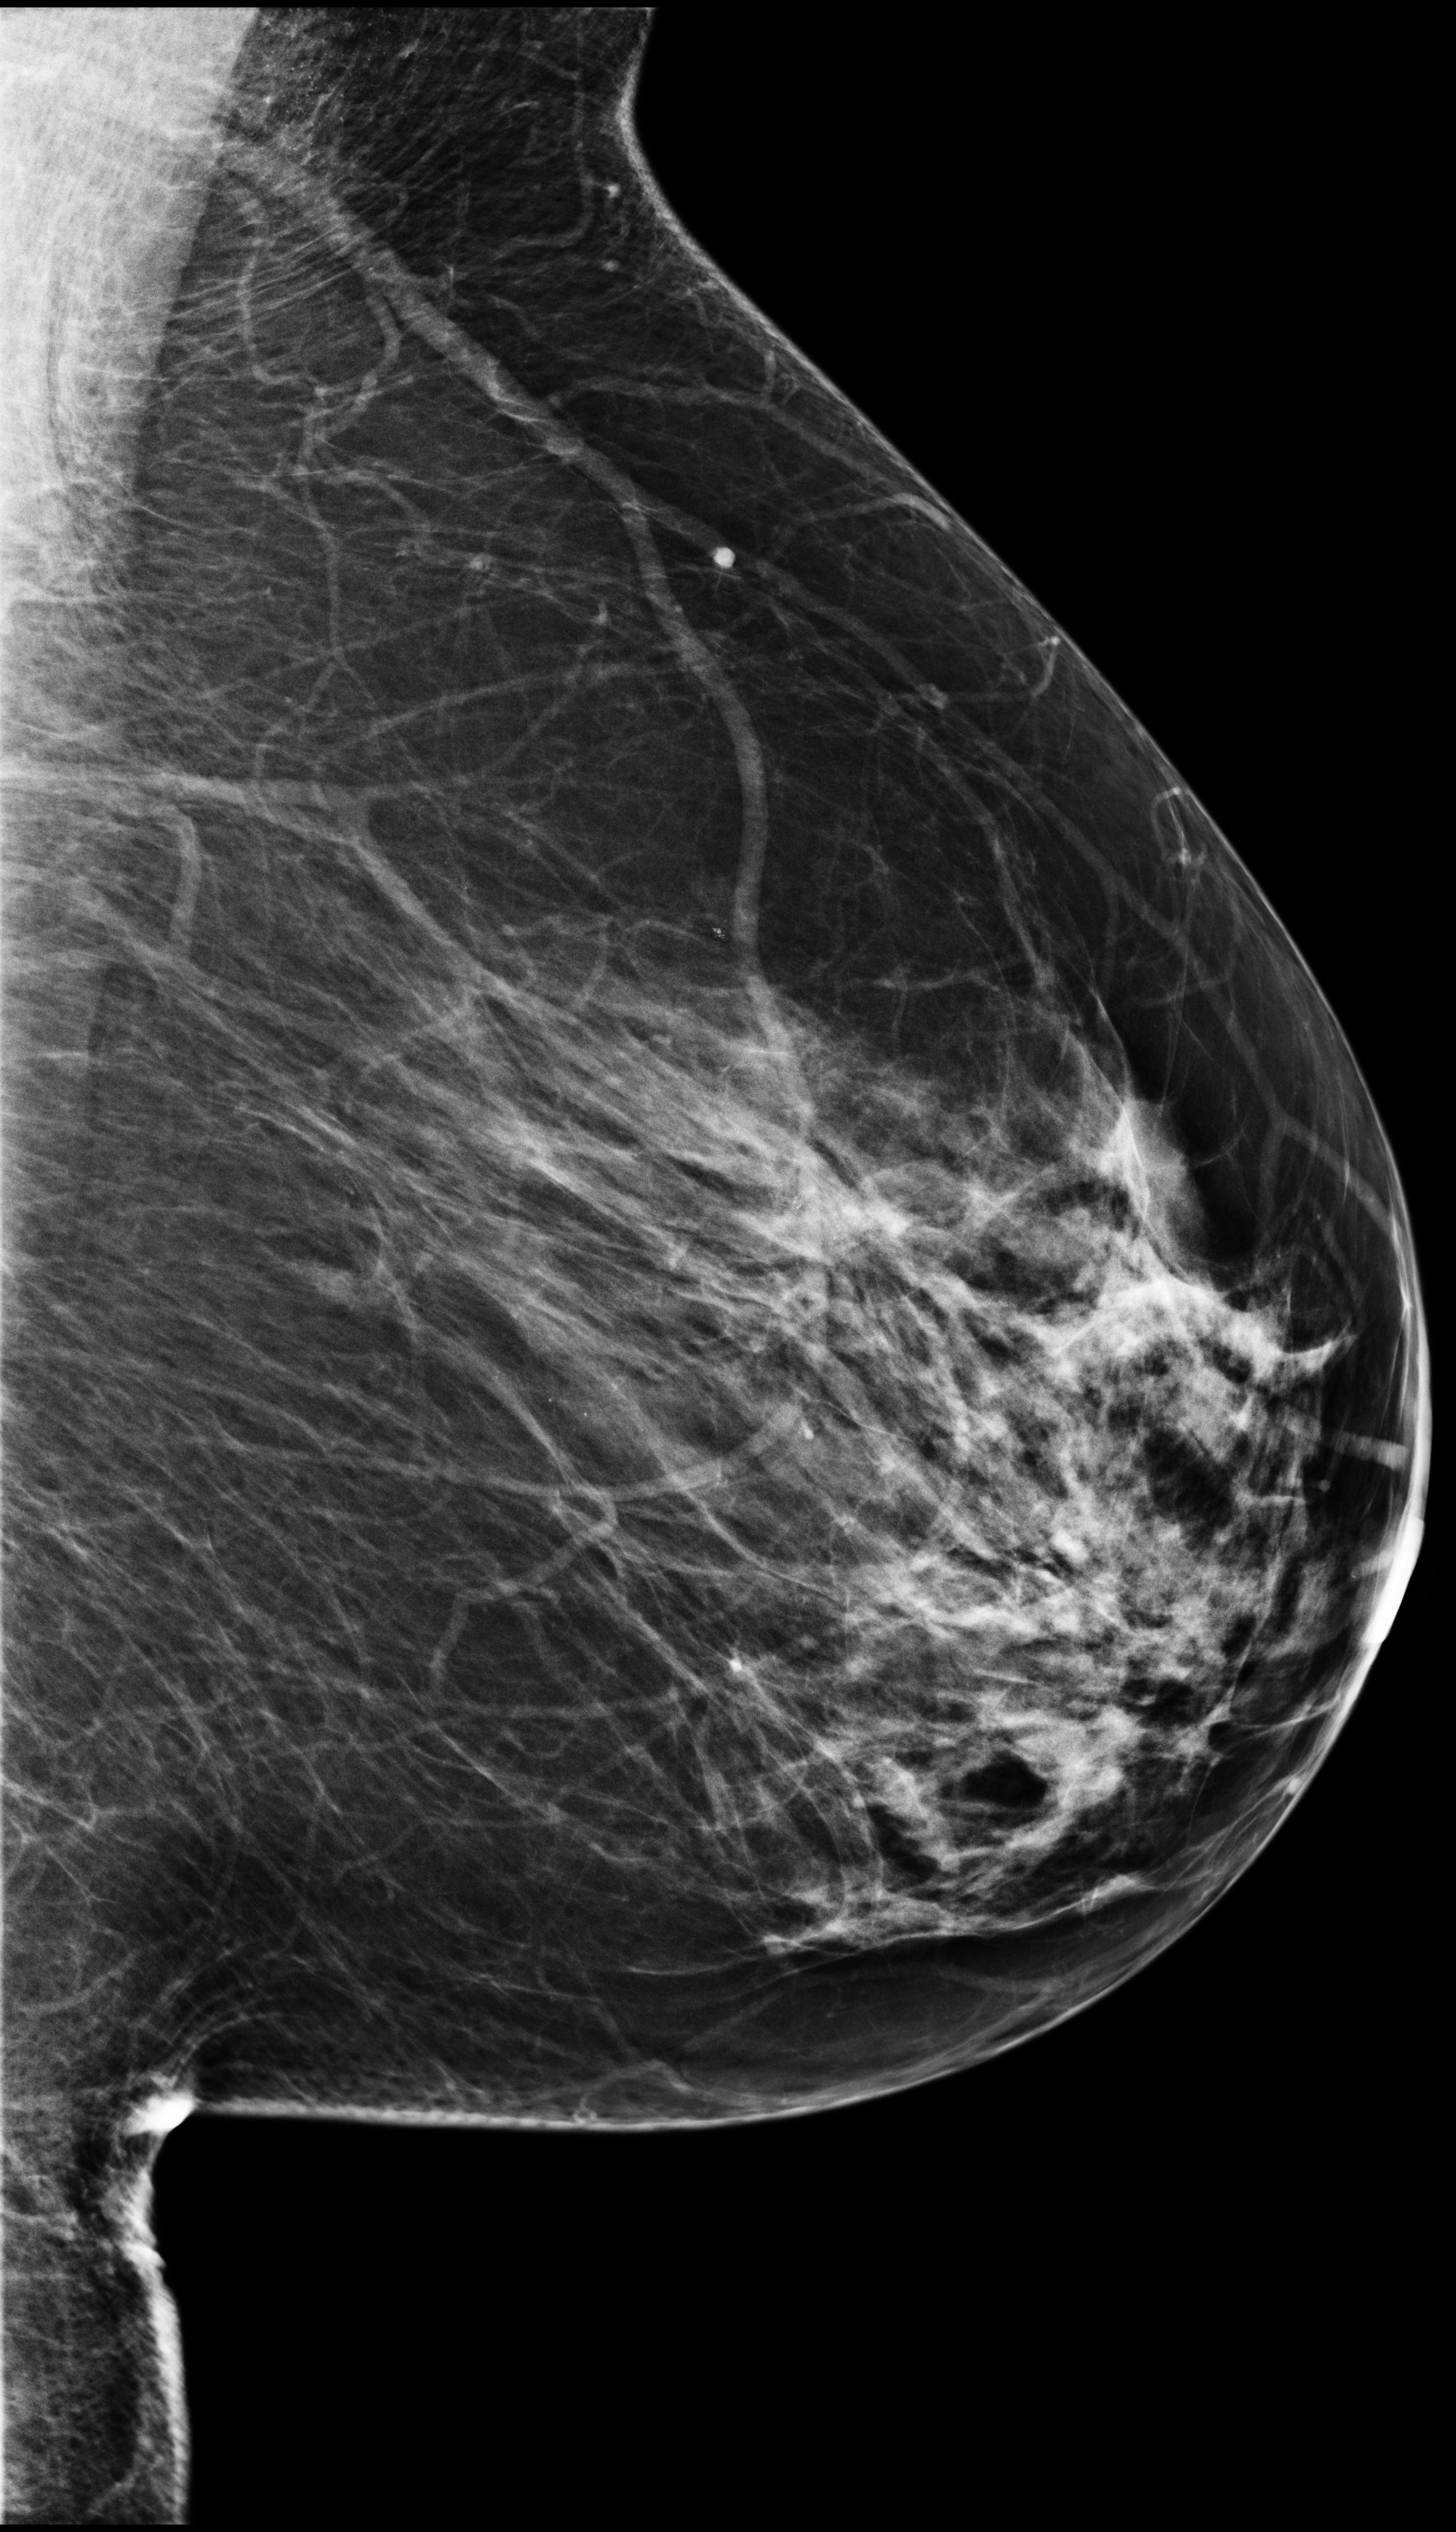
Examination: mammography. Left breast, MLO view.
Acquired on a Hologic unit.
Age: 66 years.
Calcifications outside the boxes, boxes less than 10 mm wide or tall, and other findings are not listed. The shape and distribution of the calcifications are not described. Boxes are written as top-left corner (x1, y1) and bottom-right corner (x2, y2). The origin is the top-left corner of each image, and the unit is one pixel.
Marked microcalcifications in image 1: (x1=452, y1=1337, x2=622, y2=1449); (x1=750, y1=1142, x2=891, y2=1262)
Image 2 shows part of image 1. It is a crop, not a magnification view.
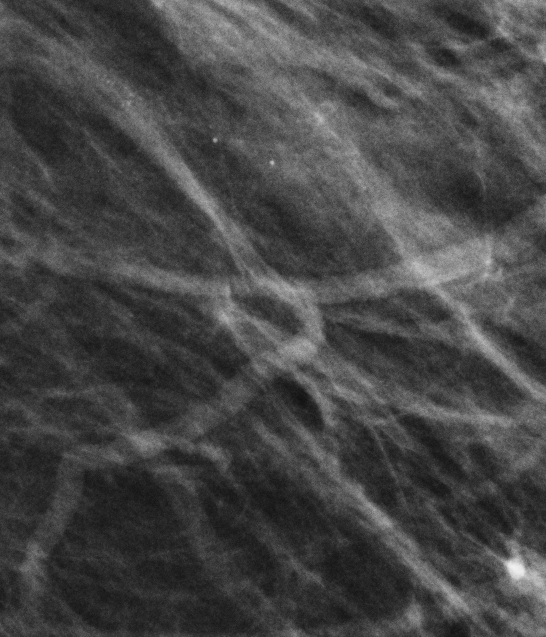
Marked microcalcifications in image 2: (x1=57, y1=38, x2=331, y2=219)
Image 2 contains the first of the boxes listed for image 1.
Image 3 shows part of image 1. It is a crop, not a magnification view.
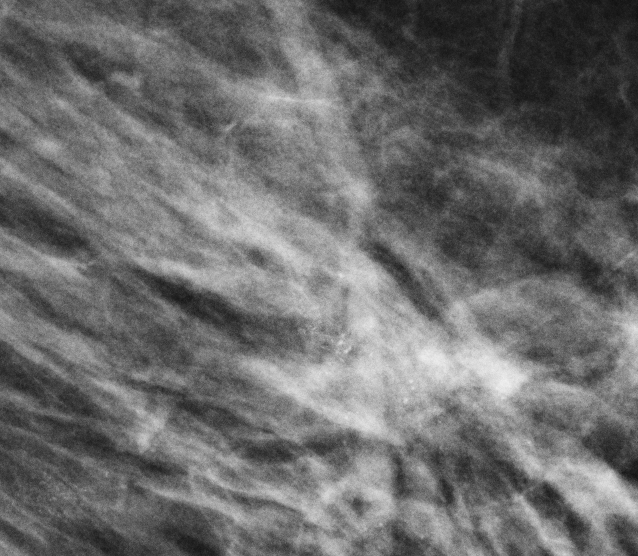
Marked microcalcifications in image 3: (x1=269, y1=246, x2=497, y2=440)
Image 3 contains the second of the boxes listed for image 1.